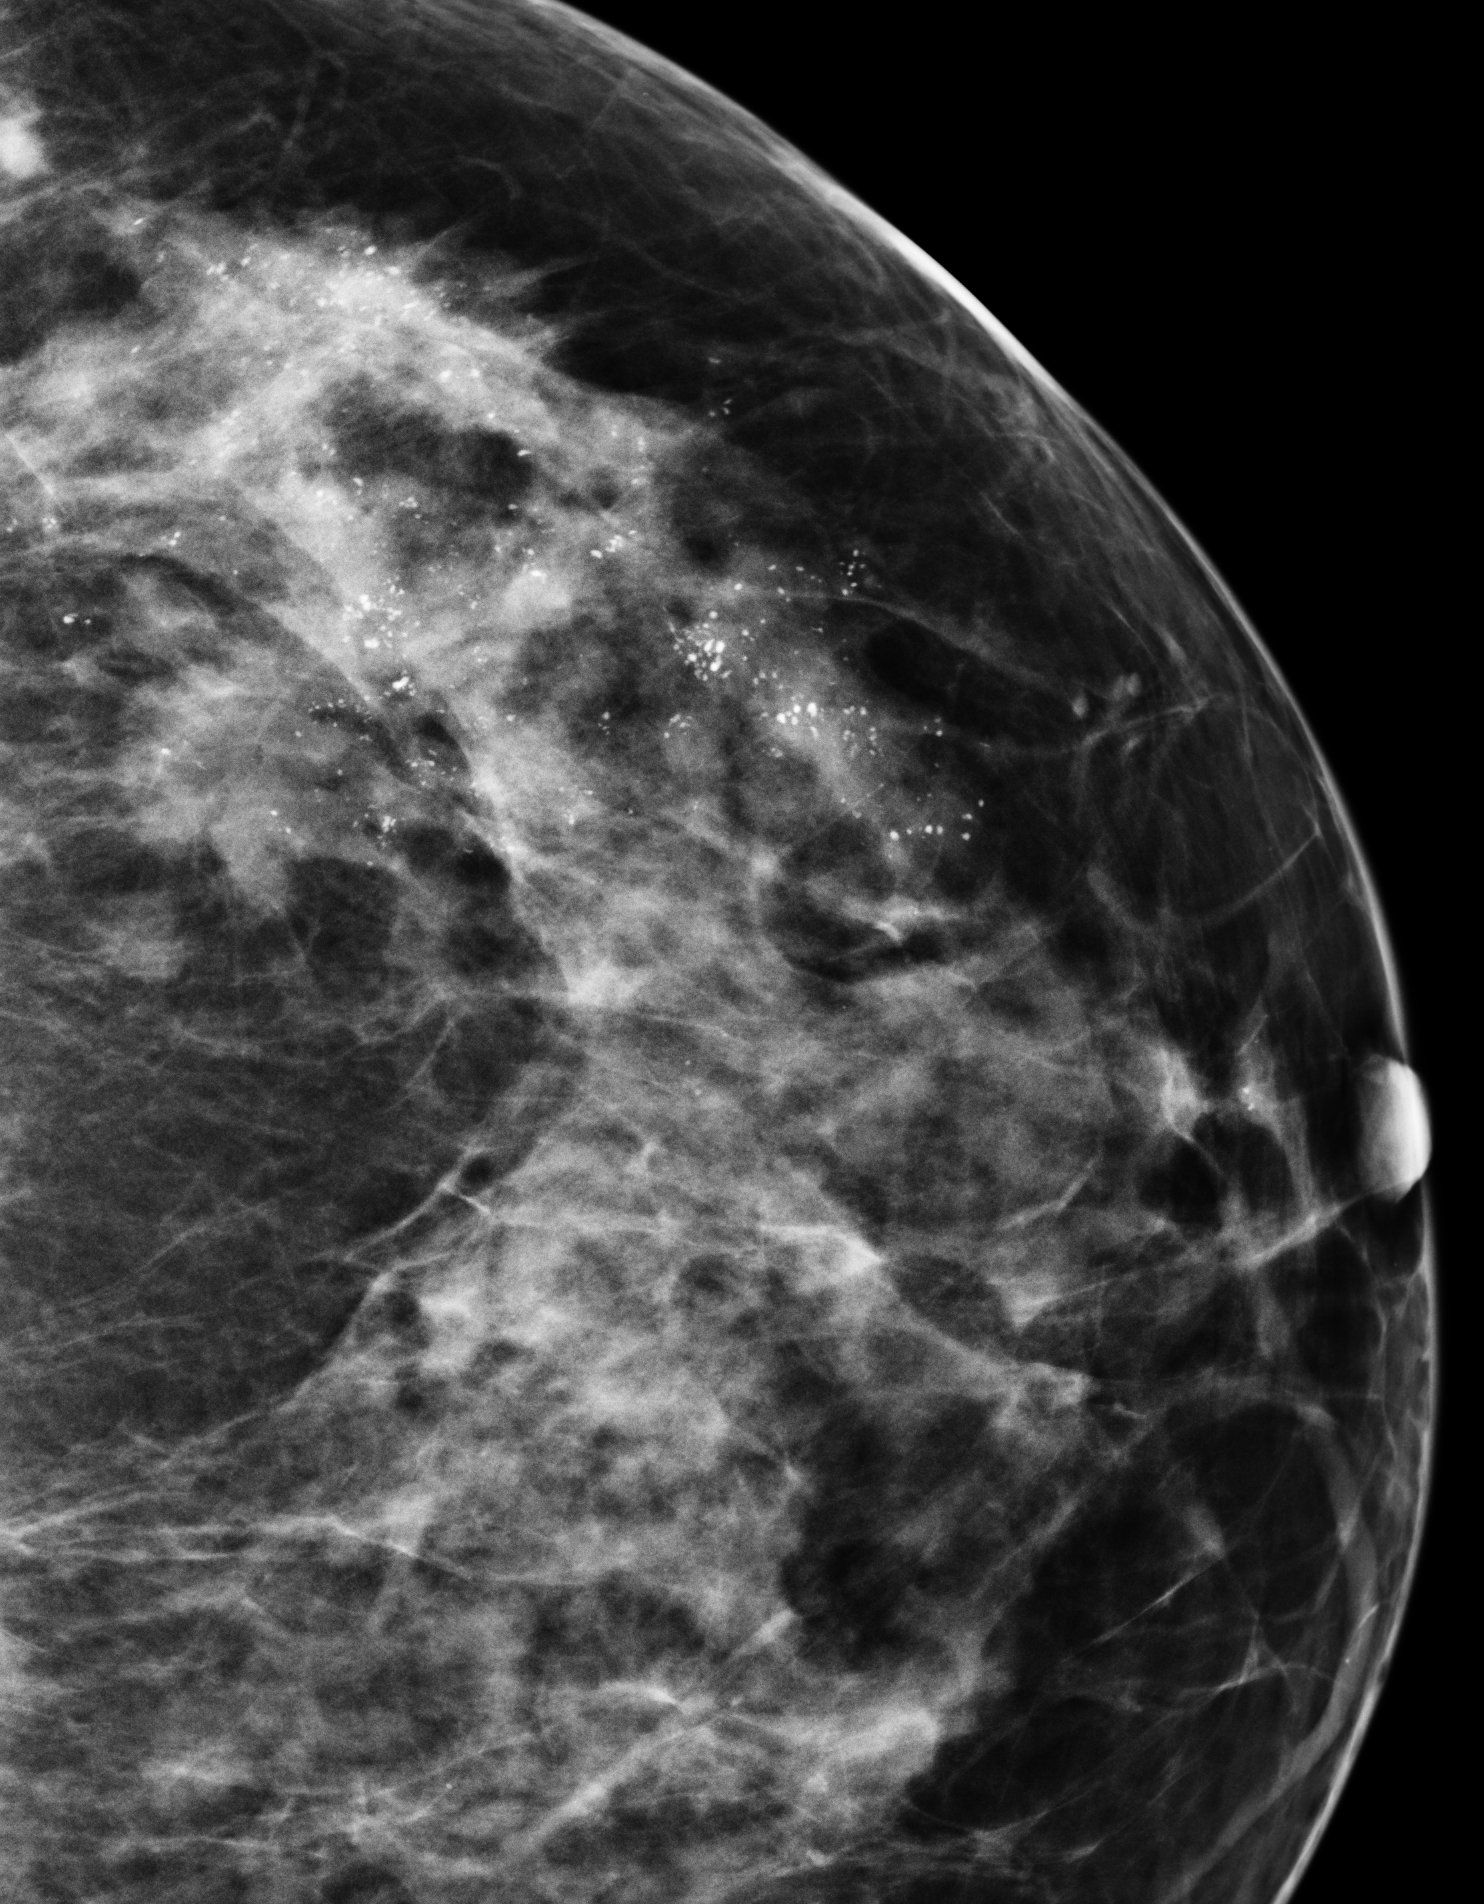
Part of a mammogram, cropped from the full view.
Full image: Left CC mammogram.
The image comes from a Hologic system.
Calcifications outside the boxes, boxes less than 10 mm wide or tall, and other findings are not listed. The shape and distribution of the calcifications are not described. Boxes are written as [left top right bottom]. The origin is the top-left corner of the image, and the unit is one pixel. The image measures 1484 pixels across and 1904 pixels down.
The radiologists marked microcalcifications: [13 107 995 1180].